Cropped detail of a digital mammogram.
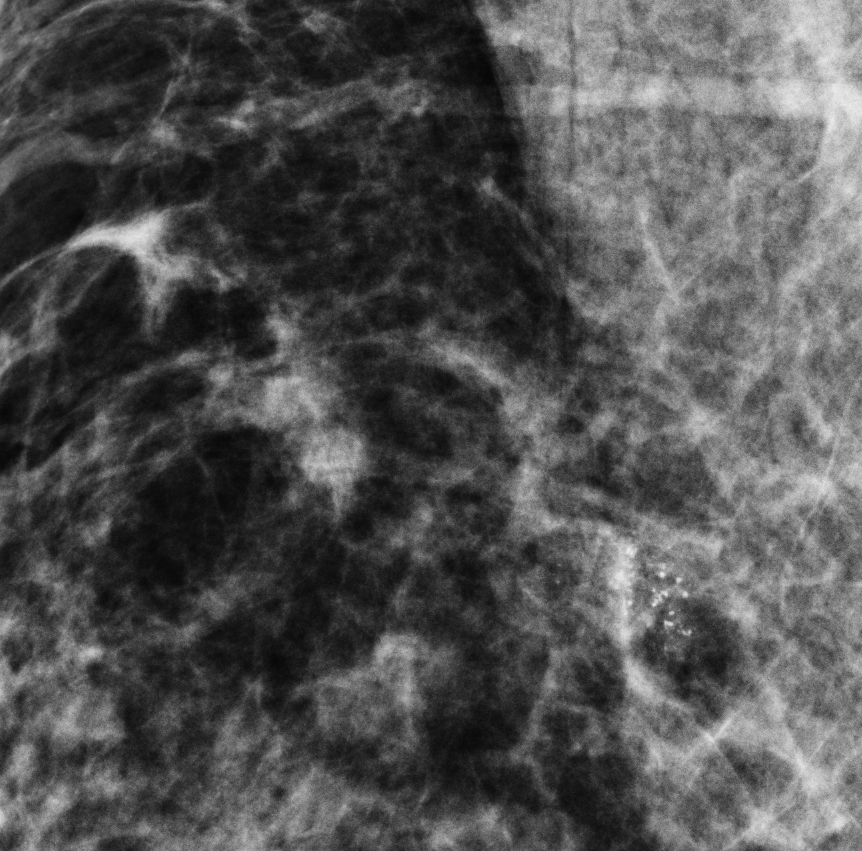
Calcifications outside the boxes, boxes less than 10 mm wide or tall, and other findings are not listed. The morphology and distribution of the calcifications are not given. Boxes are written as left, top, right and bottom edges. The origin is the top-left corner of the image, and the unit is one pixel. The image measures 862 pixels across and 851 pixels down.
Marked microcalcifications: {"left": 531, "top": 502, "right": 711, "bottom": 678}